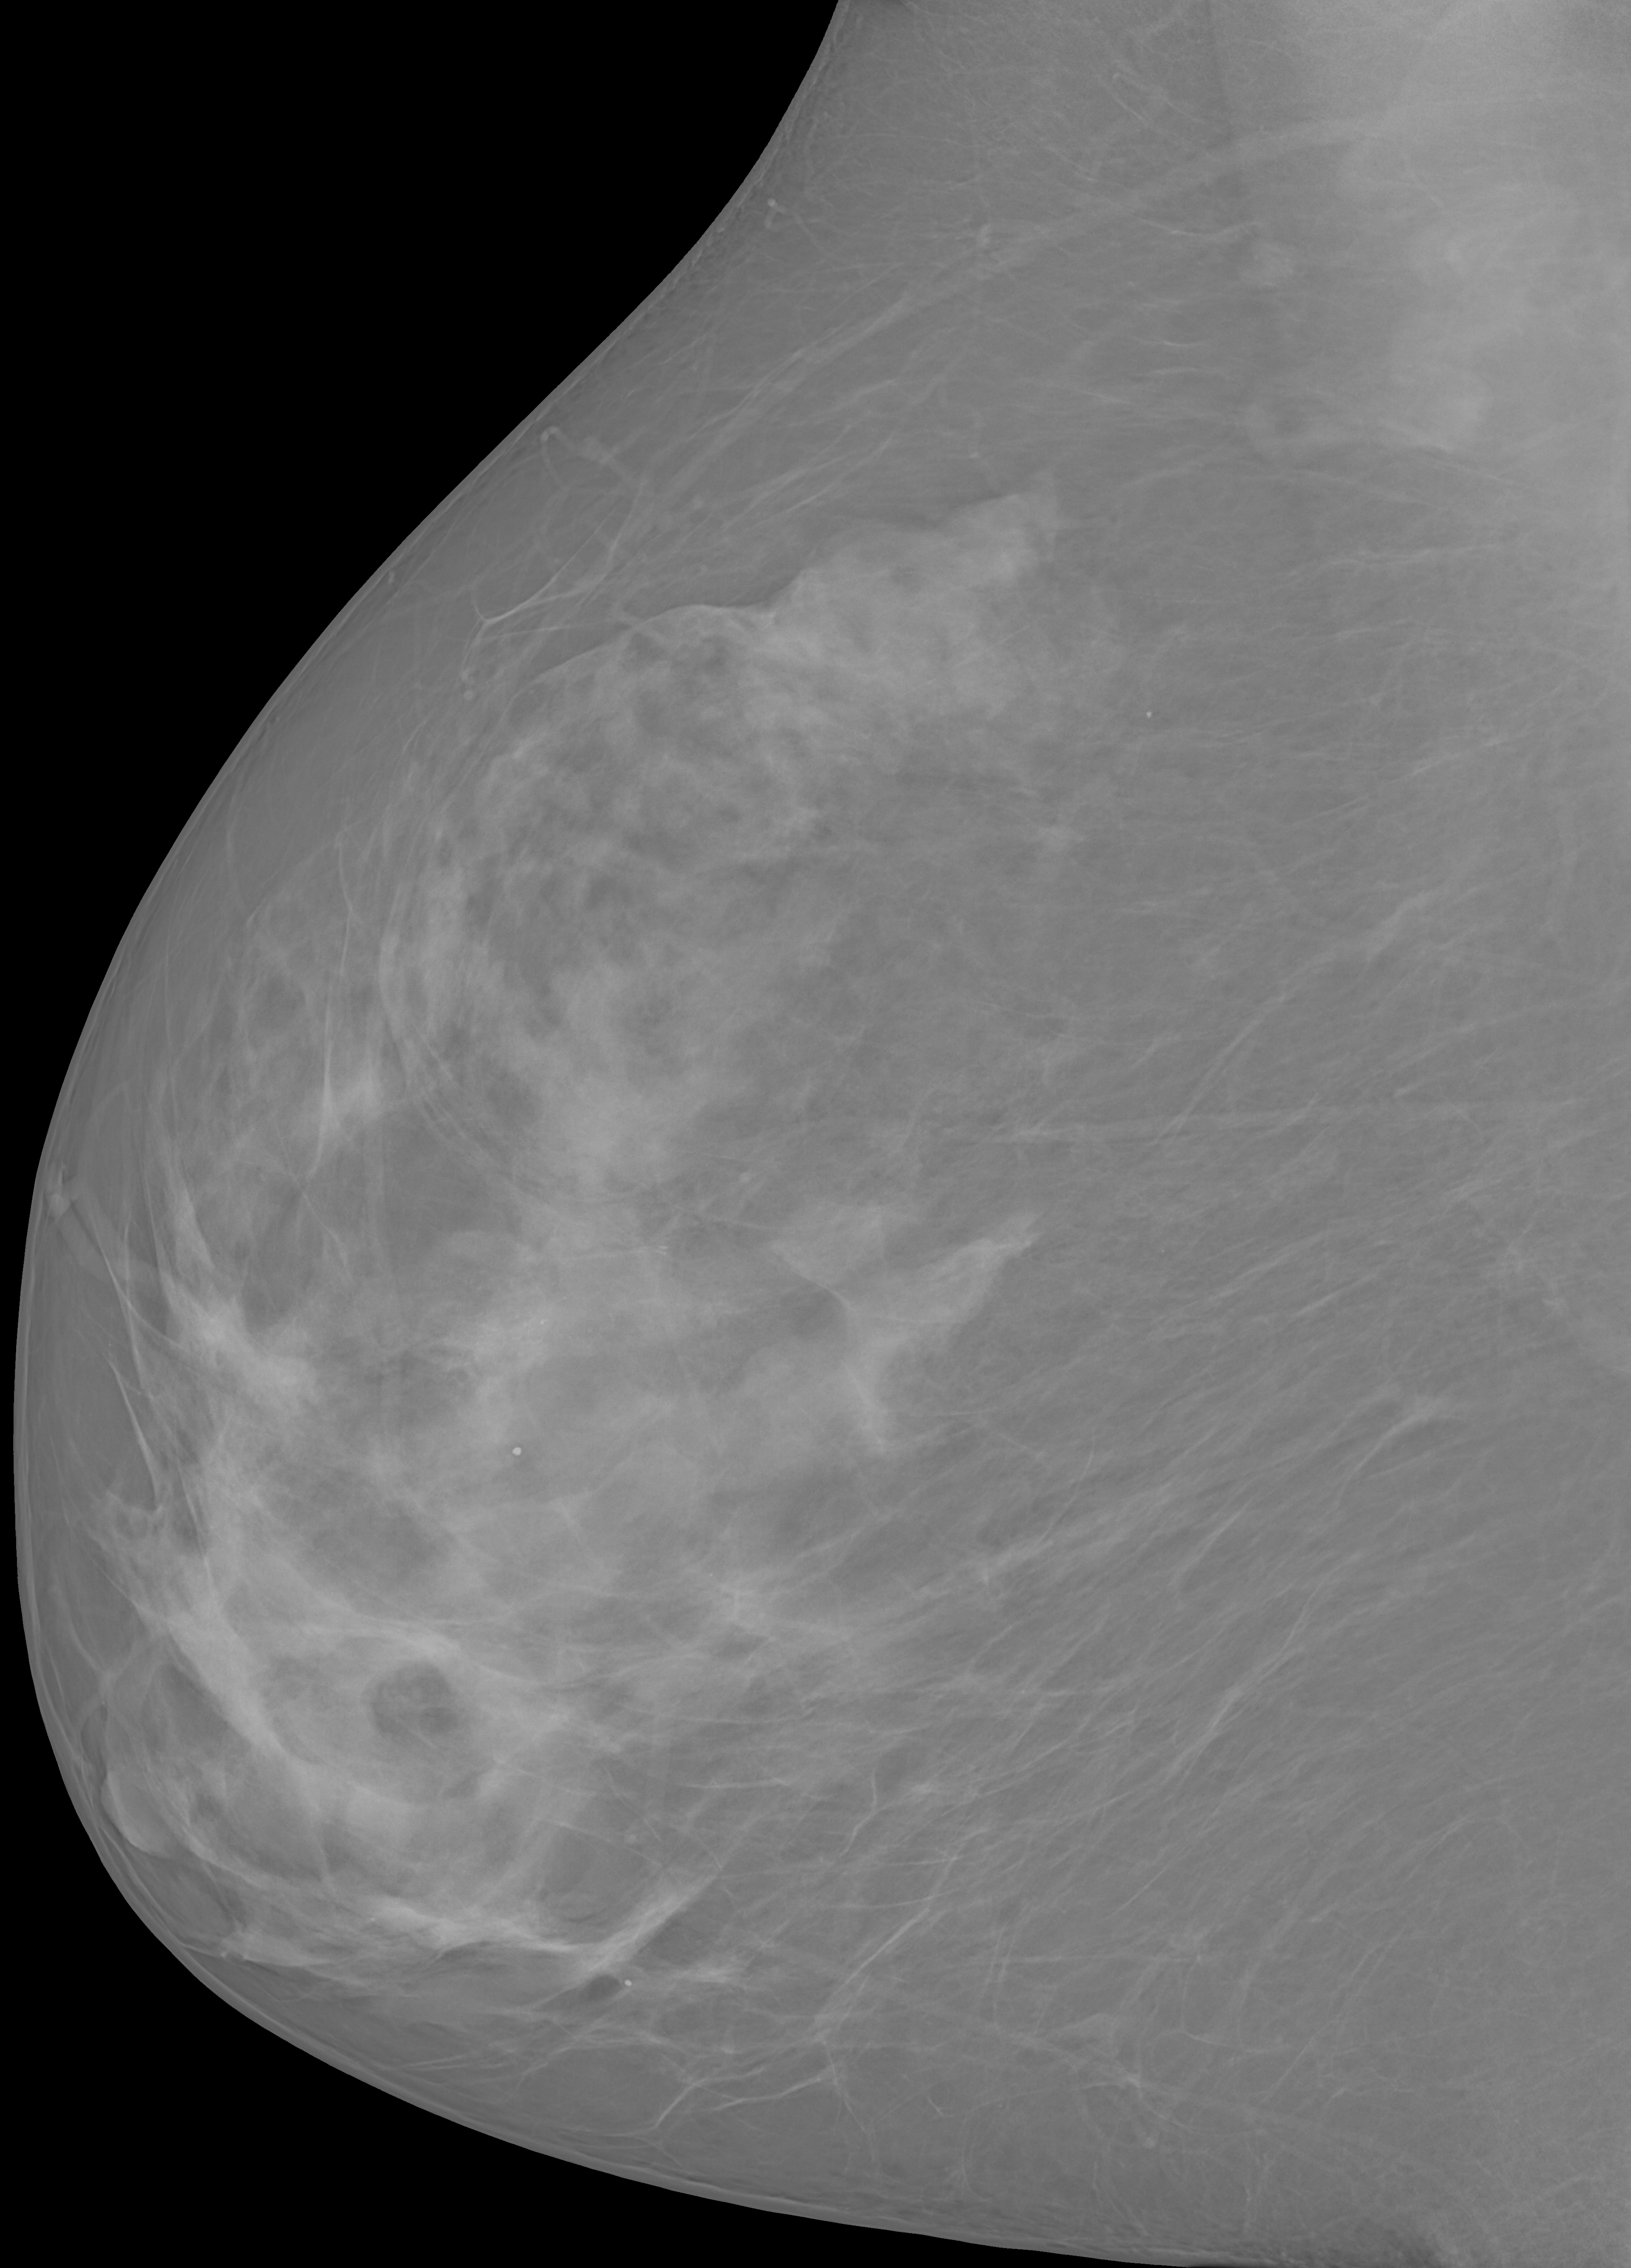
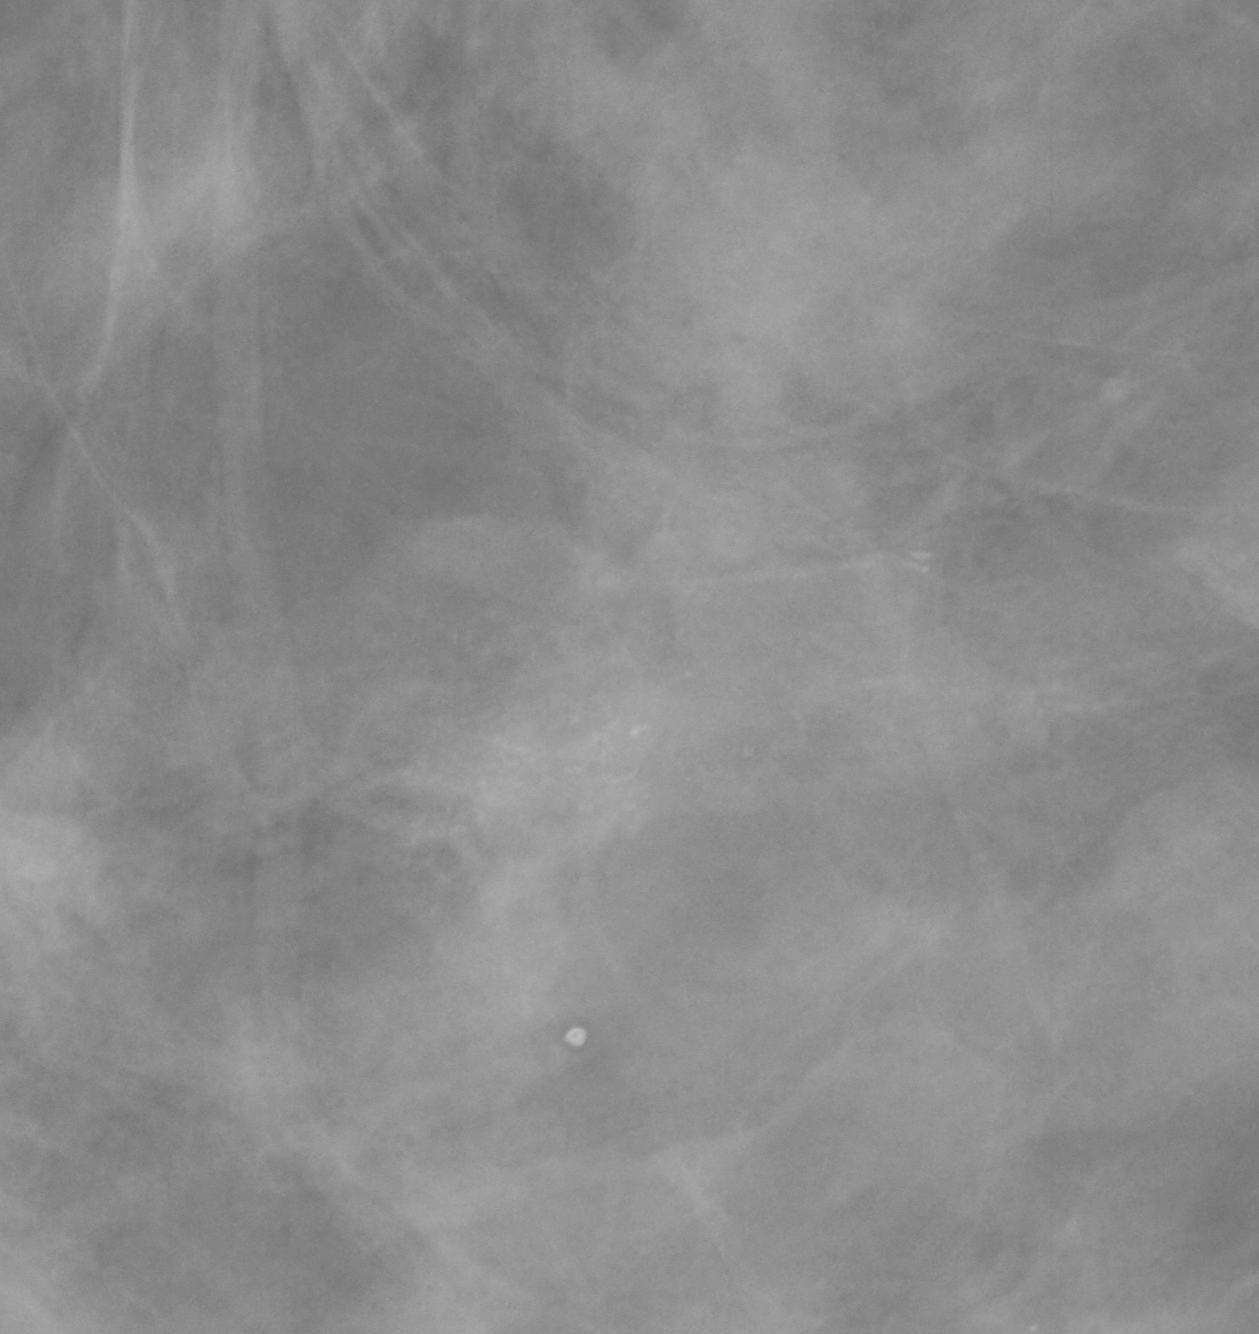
Examination: mammography. Right breast, mediolateral oblique (MLO) view.
The image comes from a Philips system.
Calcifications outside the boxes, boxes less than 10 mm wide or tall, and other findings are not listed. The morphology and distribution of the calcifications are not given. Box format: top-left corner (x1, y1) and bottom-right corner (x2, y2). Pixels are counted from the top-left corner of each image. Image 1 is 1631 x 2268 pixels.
The radiologists marked microcalcifications in image 1: (x1=423, y1=1268, x2=750, y2=1379).
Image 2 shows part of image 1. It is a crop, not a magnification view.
The marked calcifications lie within (x1=353, y1=603, x2=1125, y2=865) in image 2.